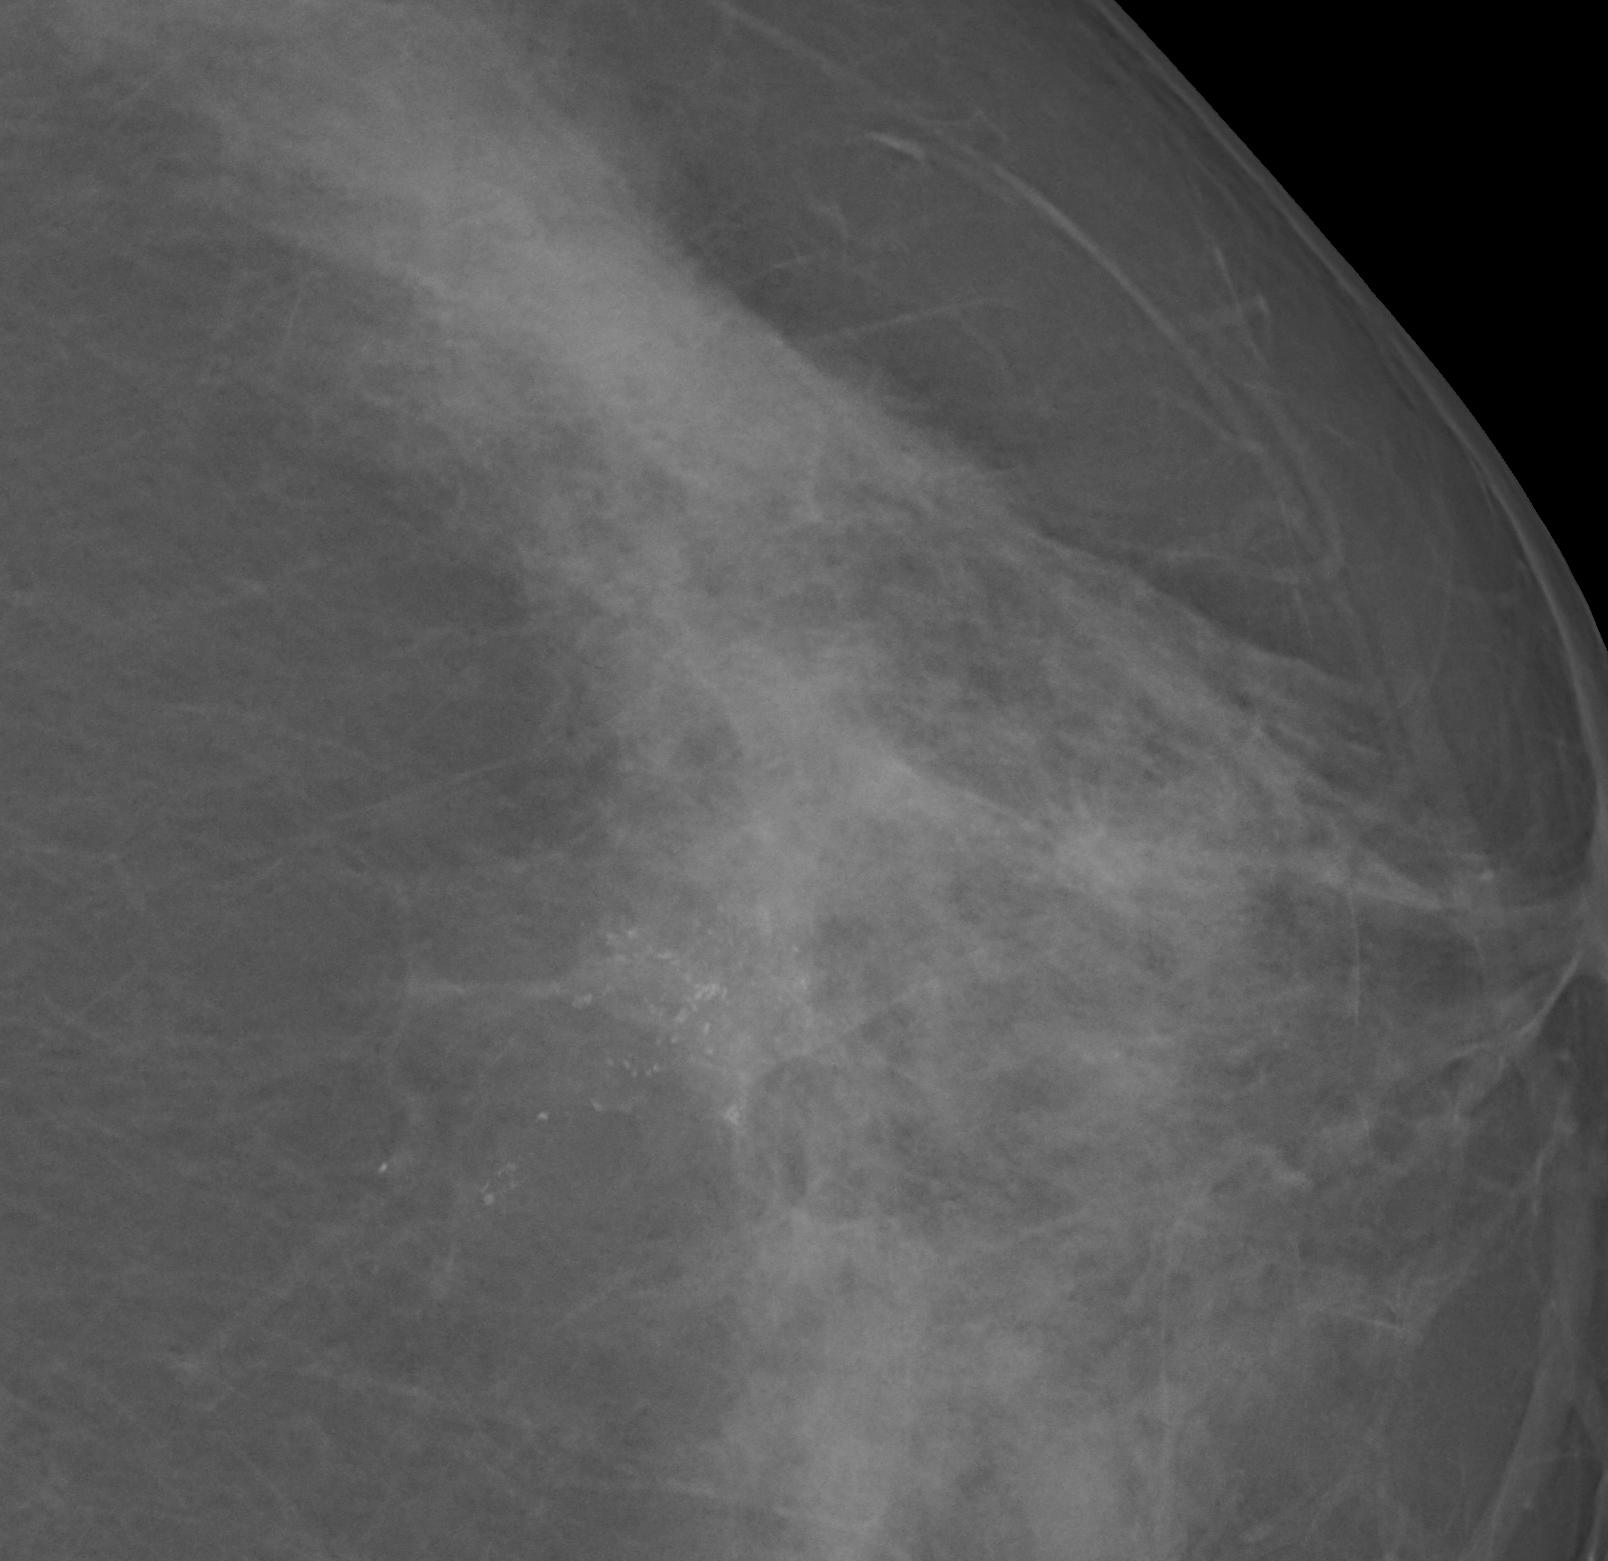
Cropped detail of a digital mammogram.
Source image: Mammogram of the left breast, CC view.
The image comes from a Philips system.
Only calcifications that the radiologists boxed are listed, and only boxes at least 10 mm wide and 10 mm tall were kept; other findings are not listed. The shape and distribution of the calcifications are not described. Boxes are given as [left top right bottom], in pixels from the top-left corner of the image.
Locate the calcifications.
In the image, one box marks calcifications, at [372 910 826 1208].